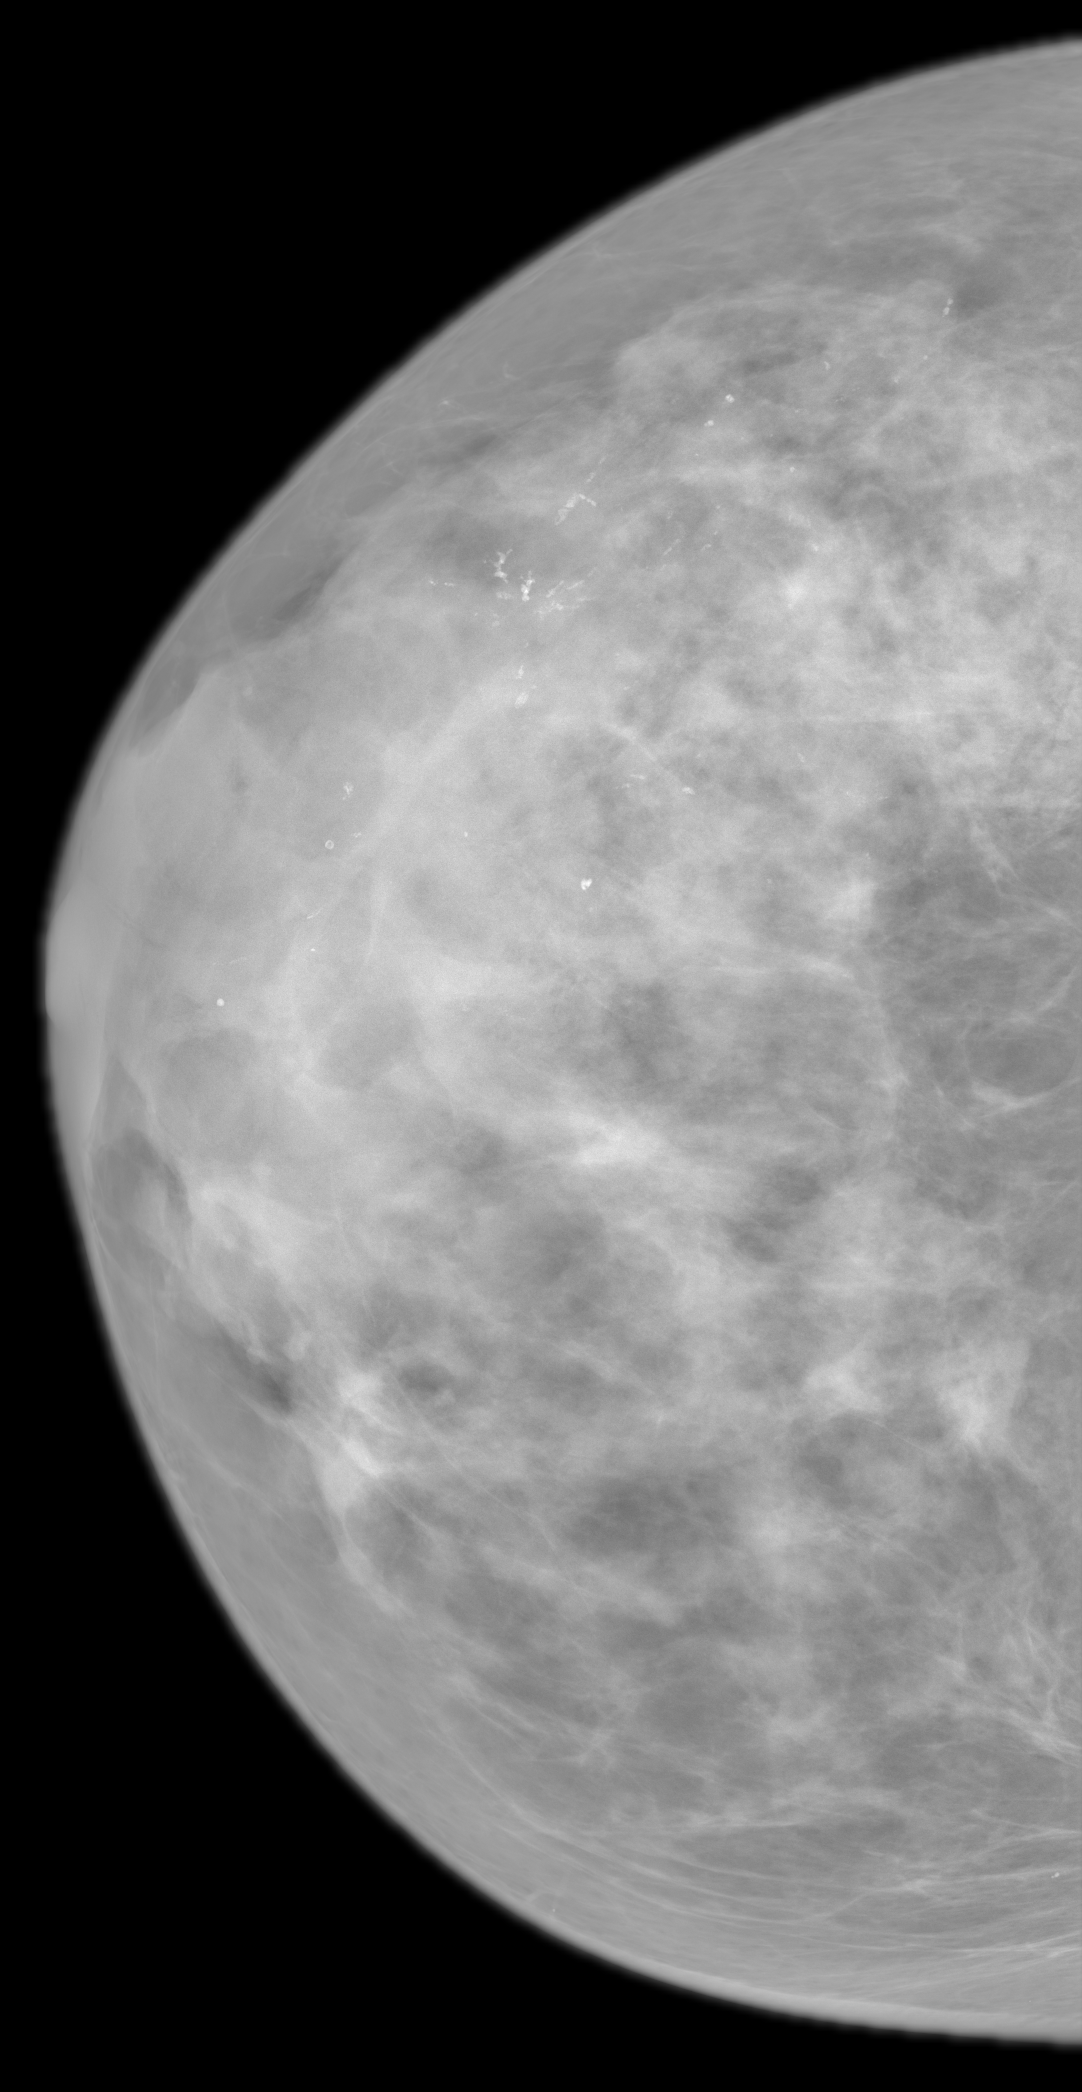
Digital mammography, right breast, craniocaudal projection.
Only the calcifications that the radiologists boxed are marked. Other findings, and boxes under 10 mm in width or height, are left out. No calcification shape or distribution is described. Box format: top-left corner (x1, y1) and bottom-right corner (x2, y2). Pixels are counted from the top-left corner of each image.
Marked microcalcifications in image 1: {"x1": 196, "y1": 290, "x2": 973, "y2": 994}
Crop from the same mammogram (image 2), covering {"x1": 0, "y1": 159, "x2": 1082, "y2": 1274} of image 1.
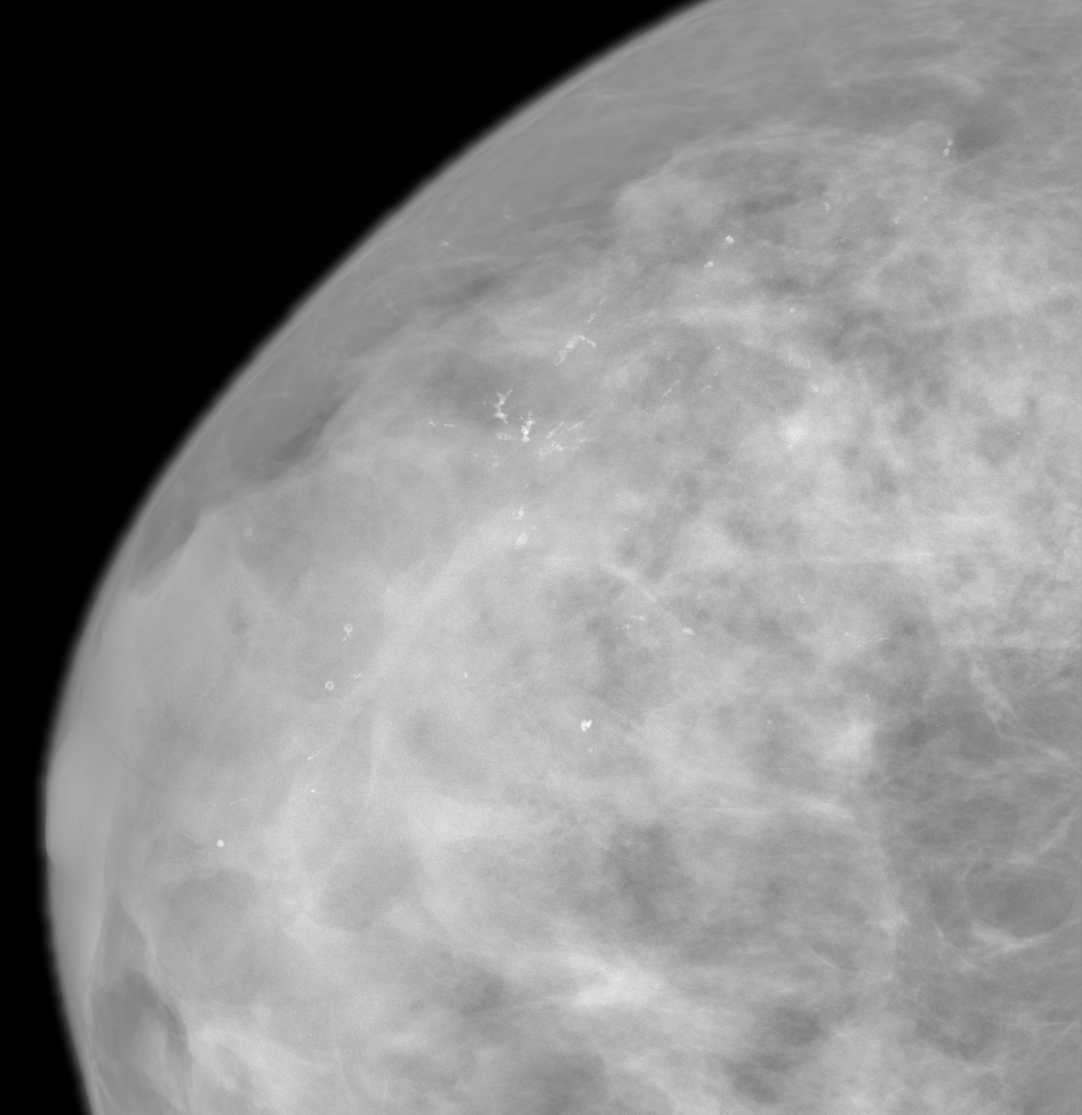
Marked microcalcifications in image 2: {"x1": 196, "y1": 131, "x2": 973, "y2": 835}